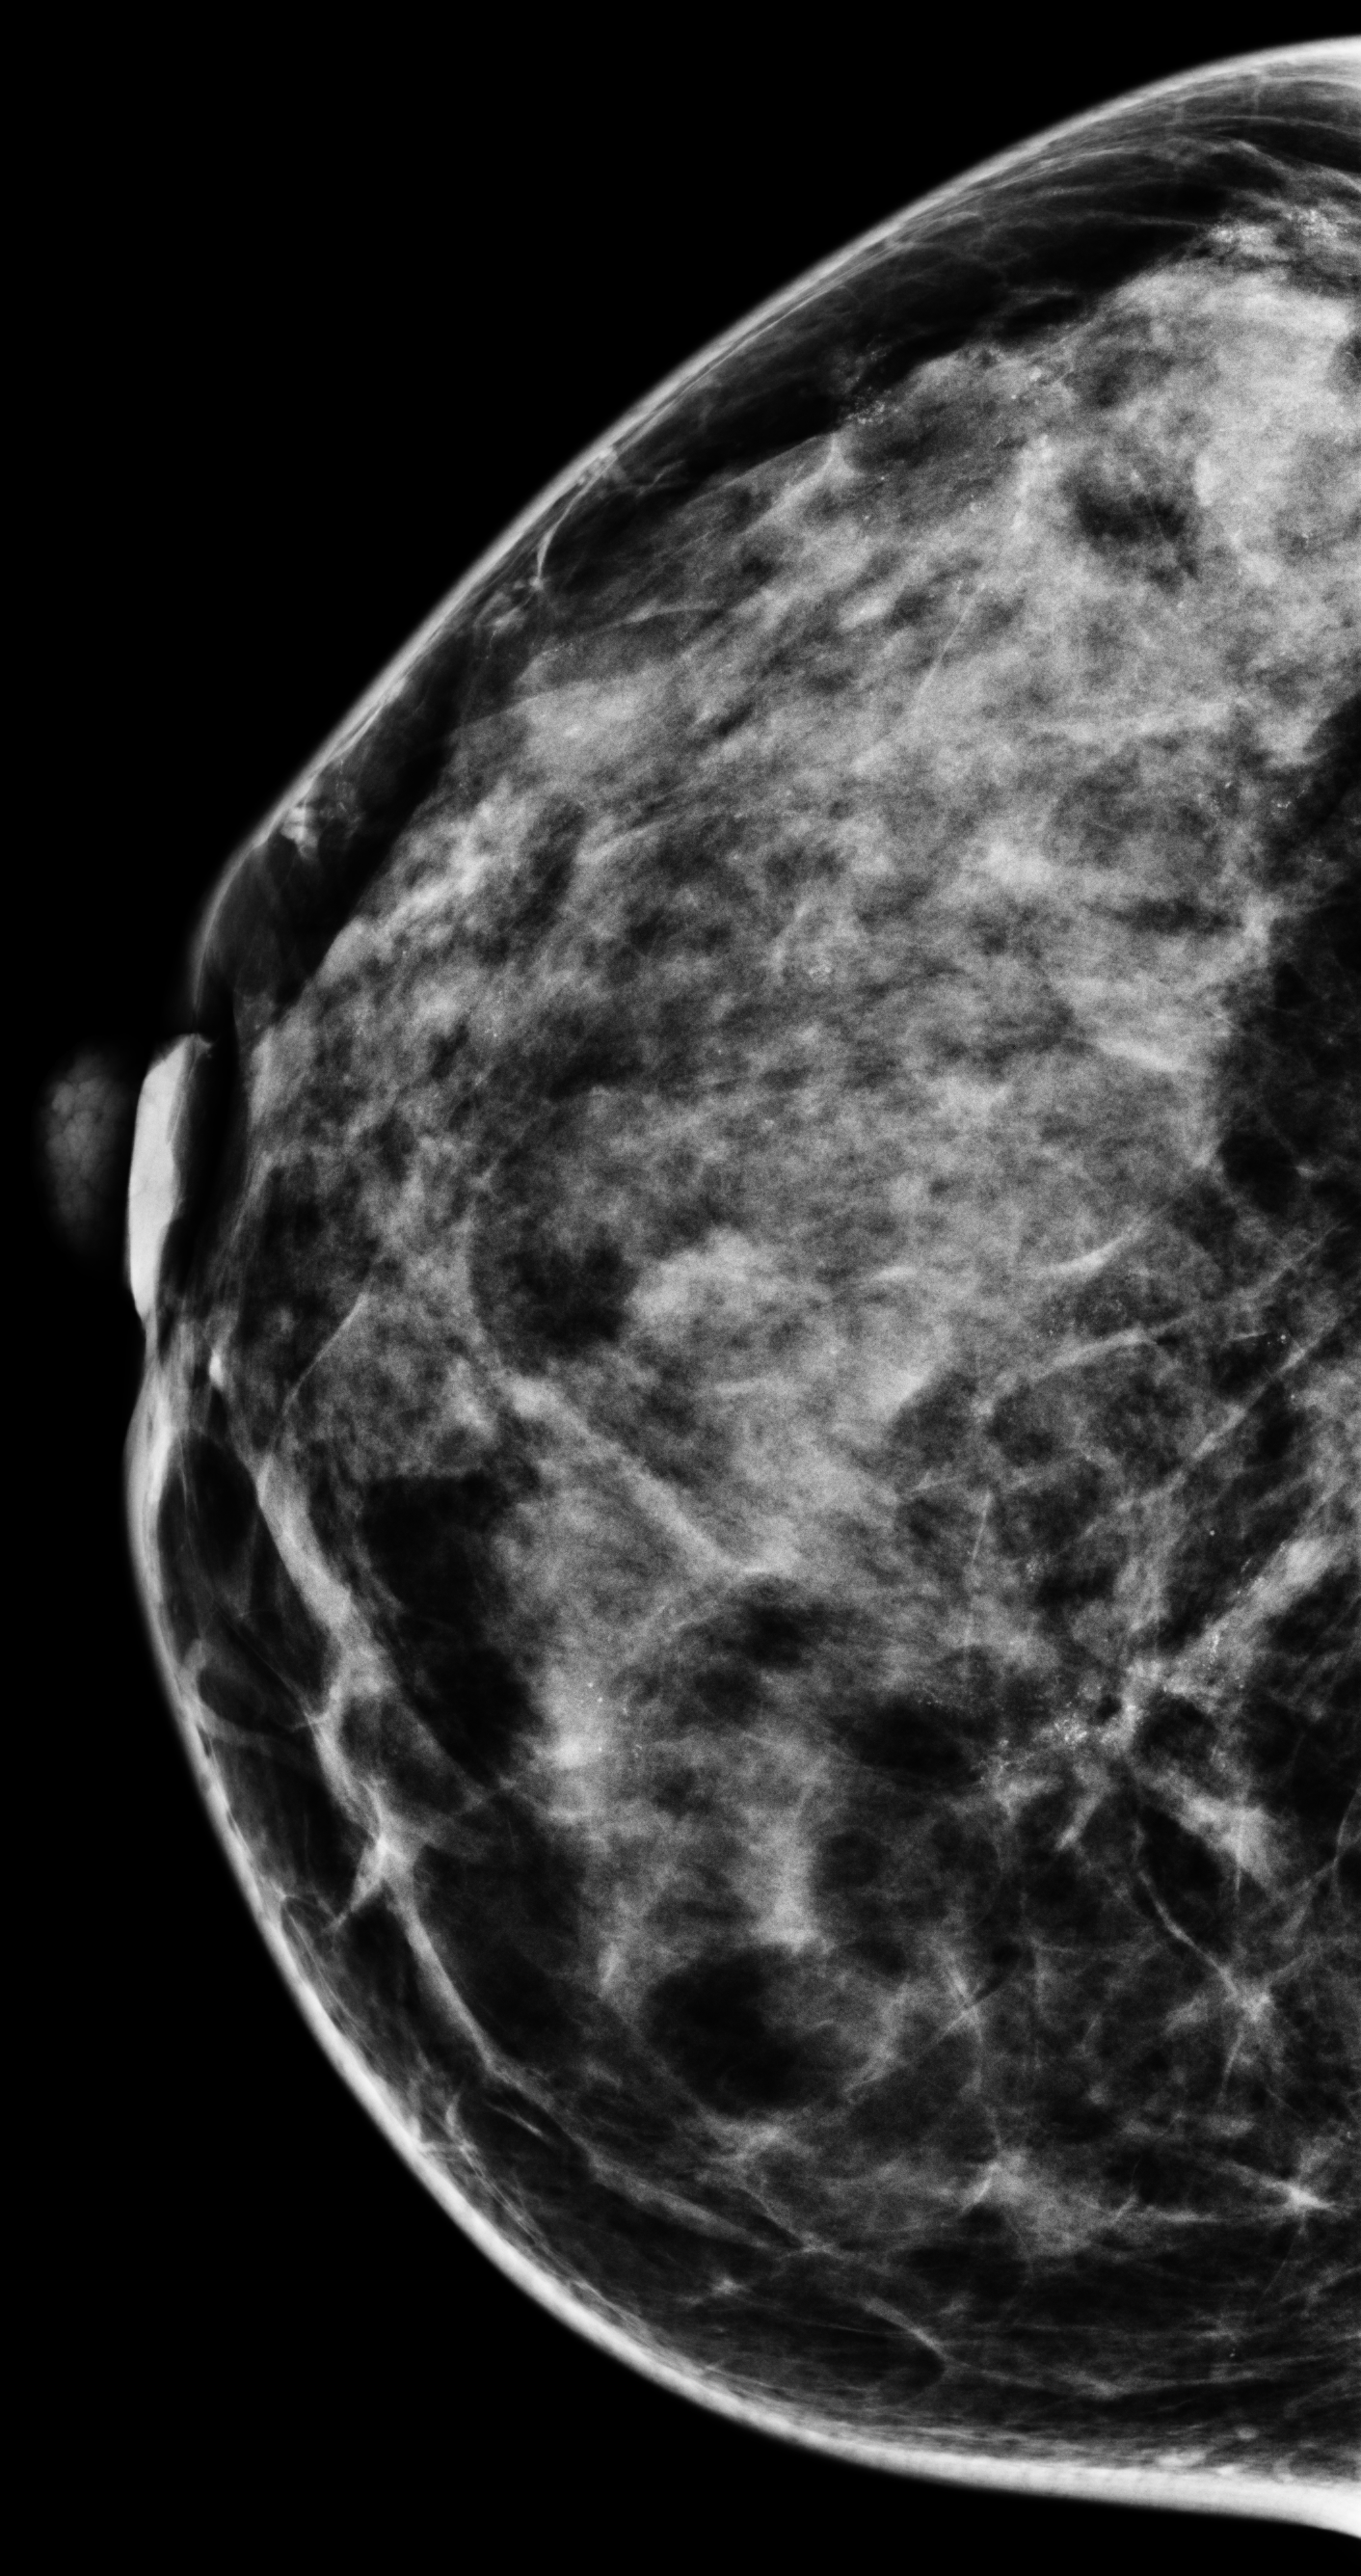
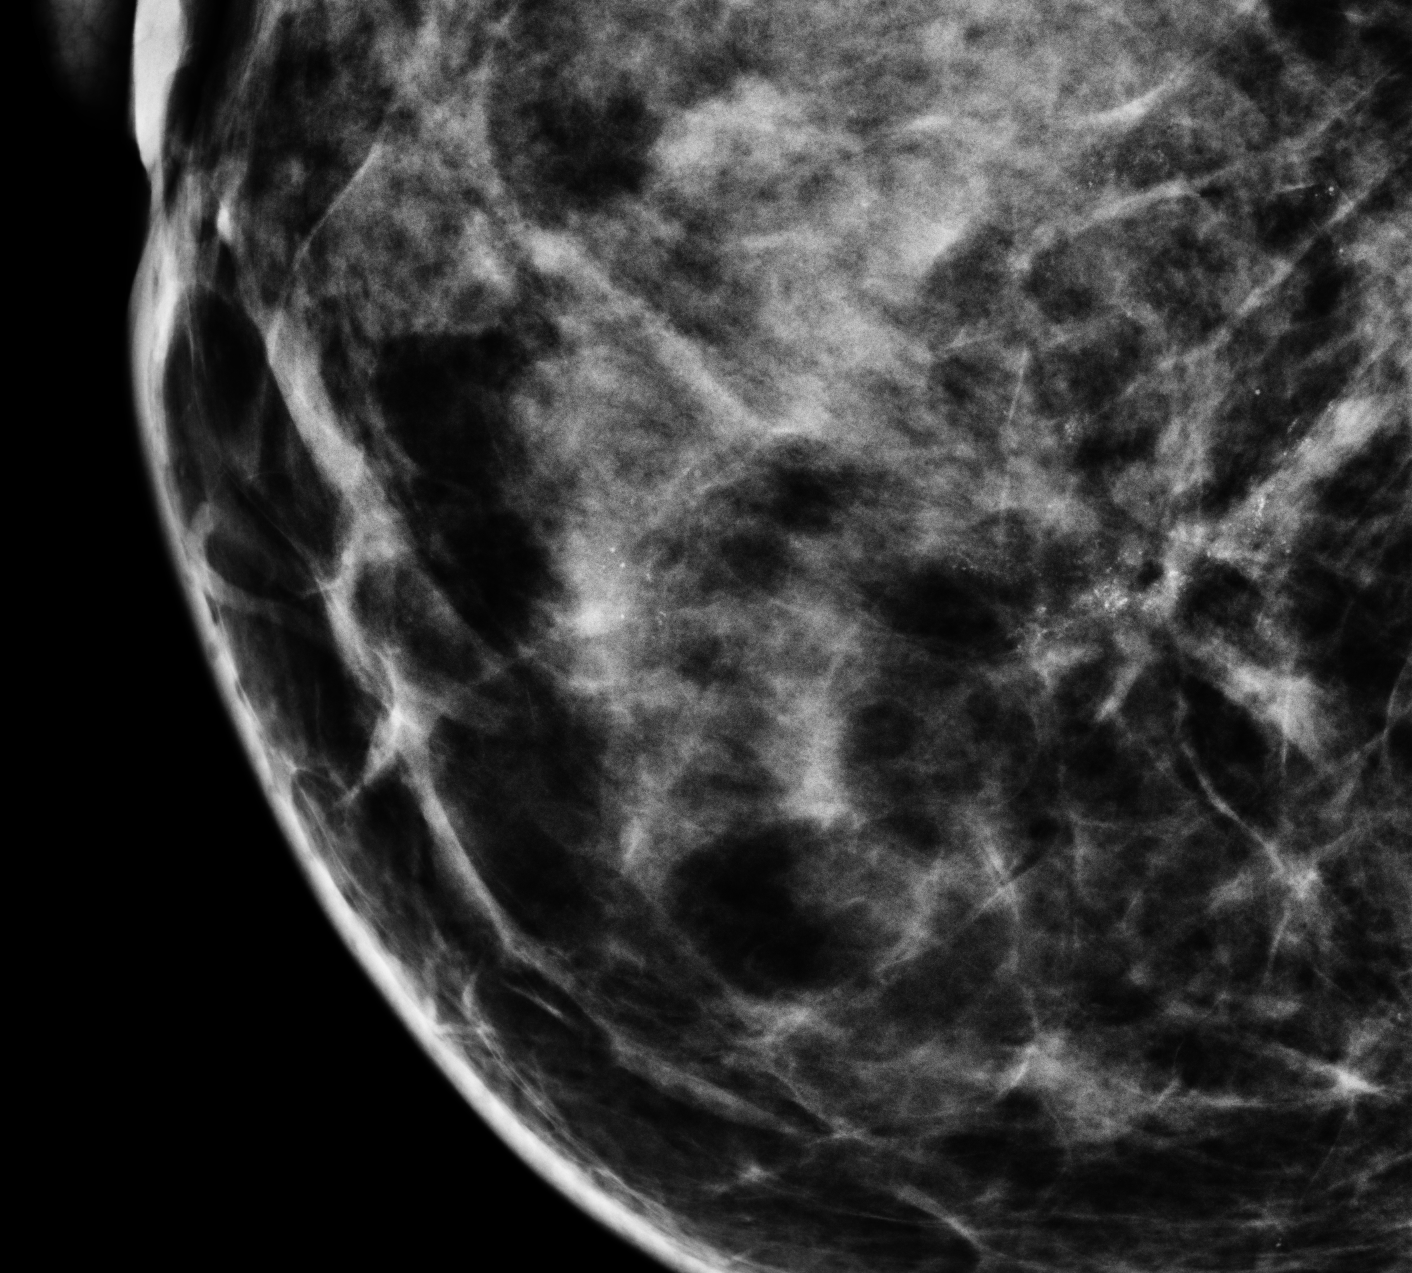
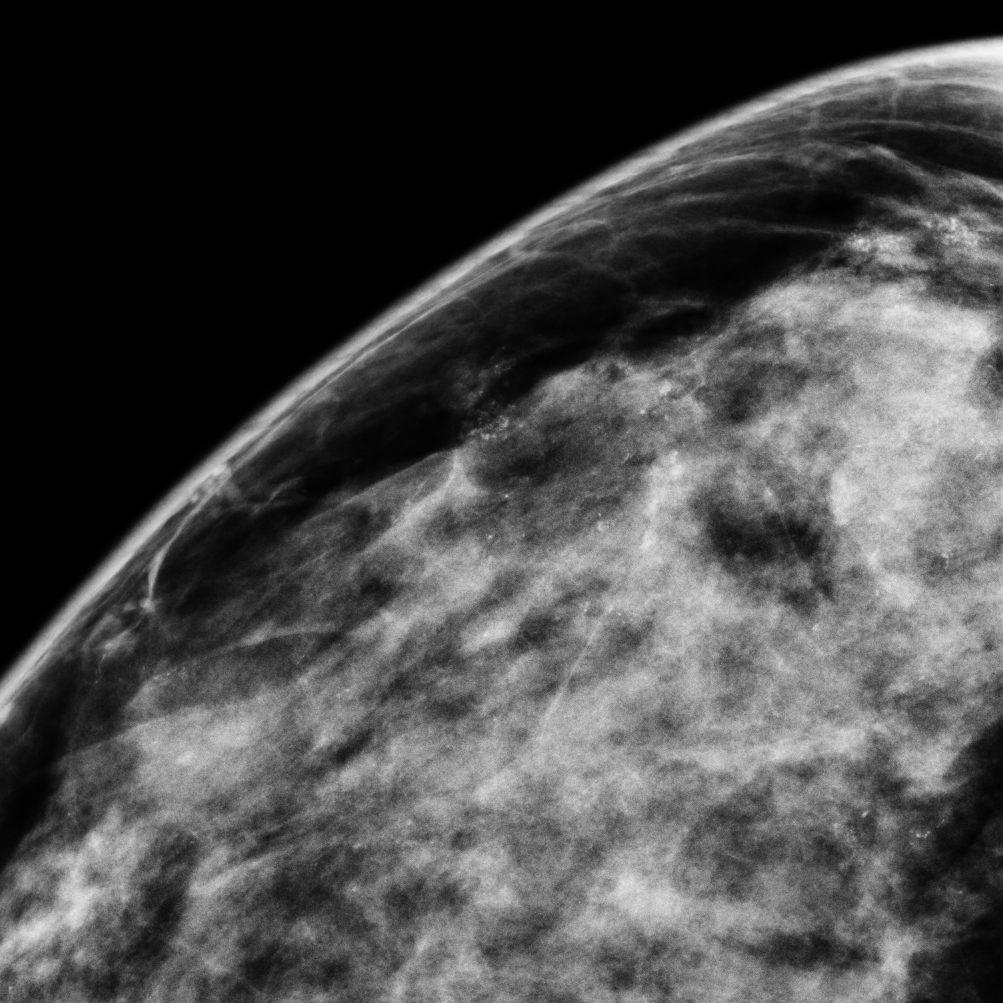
Digital mammography, right breast, CC projection.
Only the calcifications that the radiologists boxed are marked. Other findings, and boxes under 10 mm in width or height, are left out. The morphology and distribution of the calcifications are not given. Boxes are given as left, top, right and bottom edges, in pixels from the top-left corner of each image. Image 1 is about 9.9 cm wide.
Marked in image 1: microcalcifications, at (left=495, top=1495, right=1329, bottom=1908) and (left=851, top=185, right=1345, bottom=649).
The boxes measure about 61 x 30 mm and 36 x 34 mm (width x height).
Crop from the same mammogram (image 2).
Microcalcifications are marked in image 2 (one box): (left=514, top=353, right=1379, bottom=781).
Image 2 contains the first of the boxes listed for image 1.
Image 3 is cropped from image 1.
The radiologists marked microcalcifications in image 3: (left=474, top=192, right=986, bottom=673).
Image 3 contains the second of the boxes listed for image 1.